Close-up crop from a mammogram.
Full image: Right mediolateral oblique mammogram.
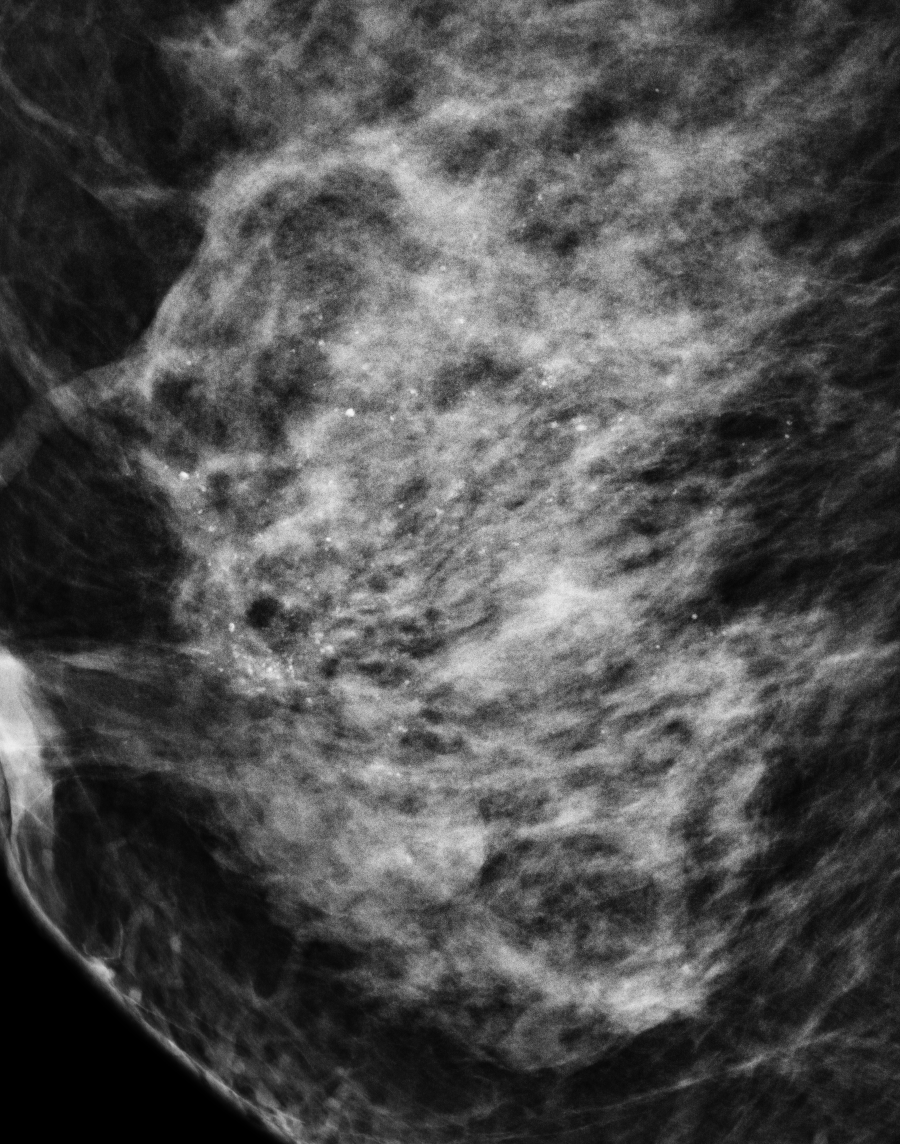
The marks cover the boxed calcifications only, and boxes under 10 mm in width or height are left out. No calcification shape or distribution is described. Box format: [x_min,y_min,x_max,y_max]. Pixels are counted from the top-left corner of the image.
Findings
Microcalcifications are marked (one box): [154,433,527,728].